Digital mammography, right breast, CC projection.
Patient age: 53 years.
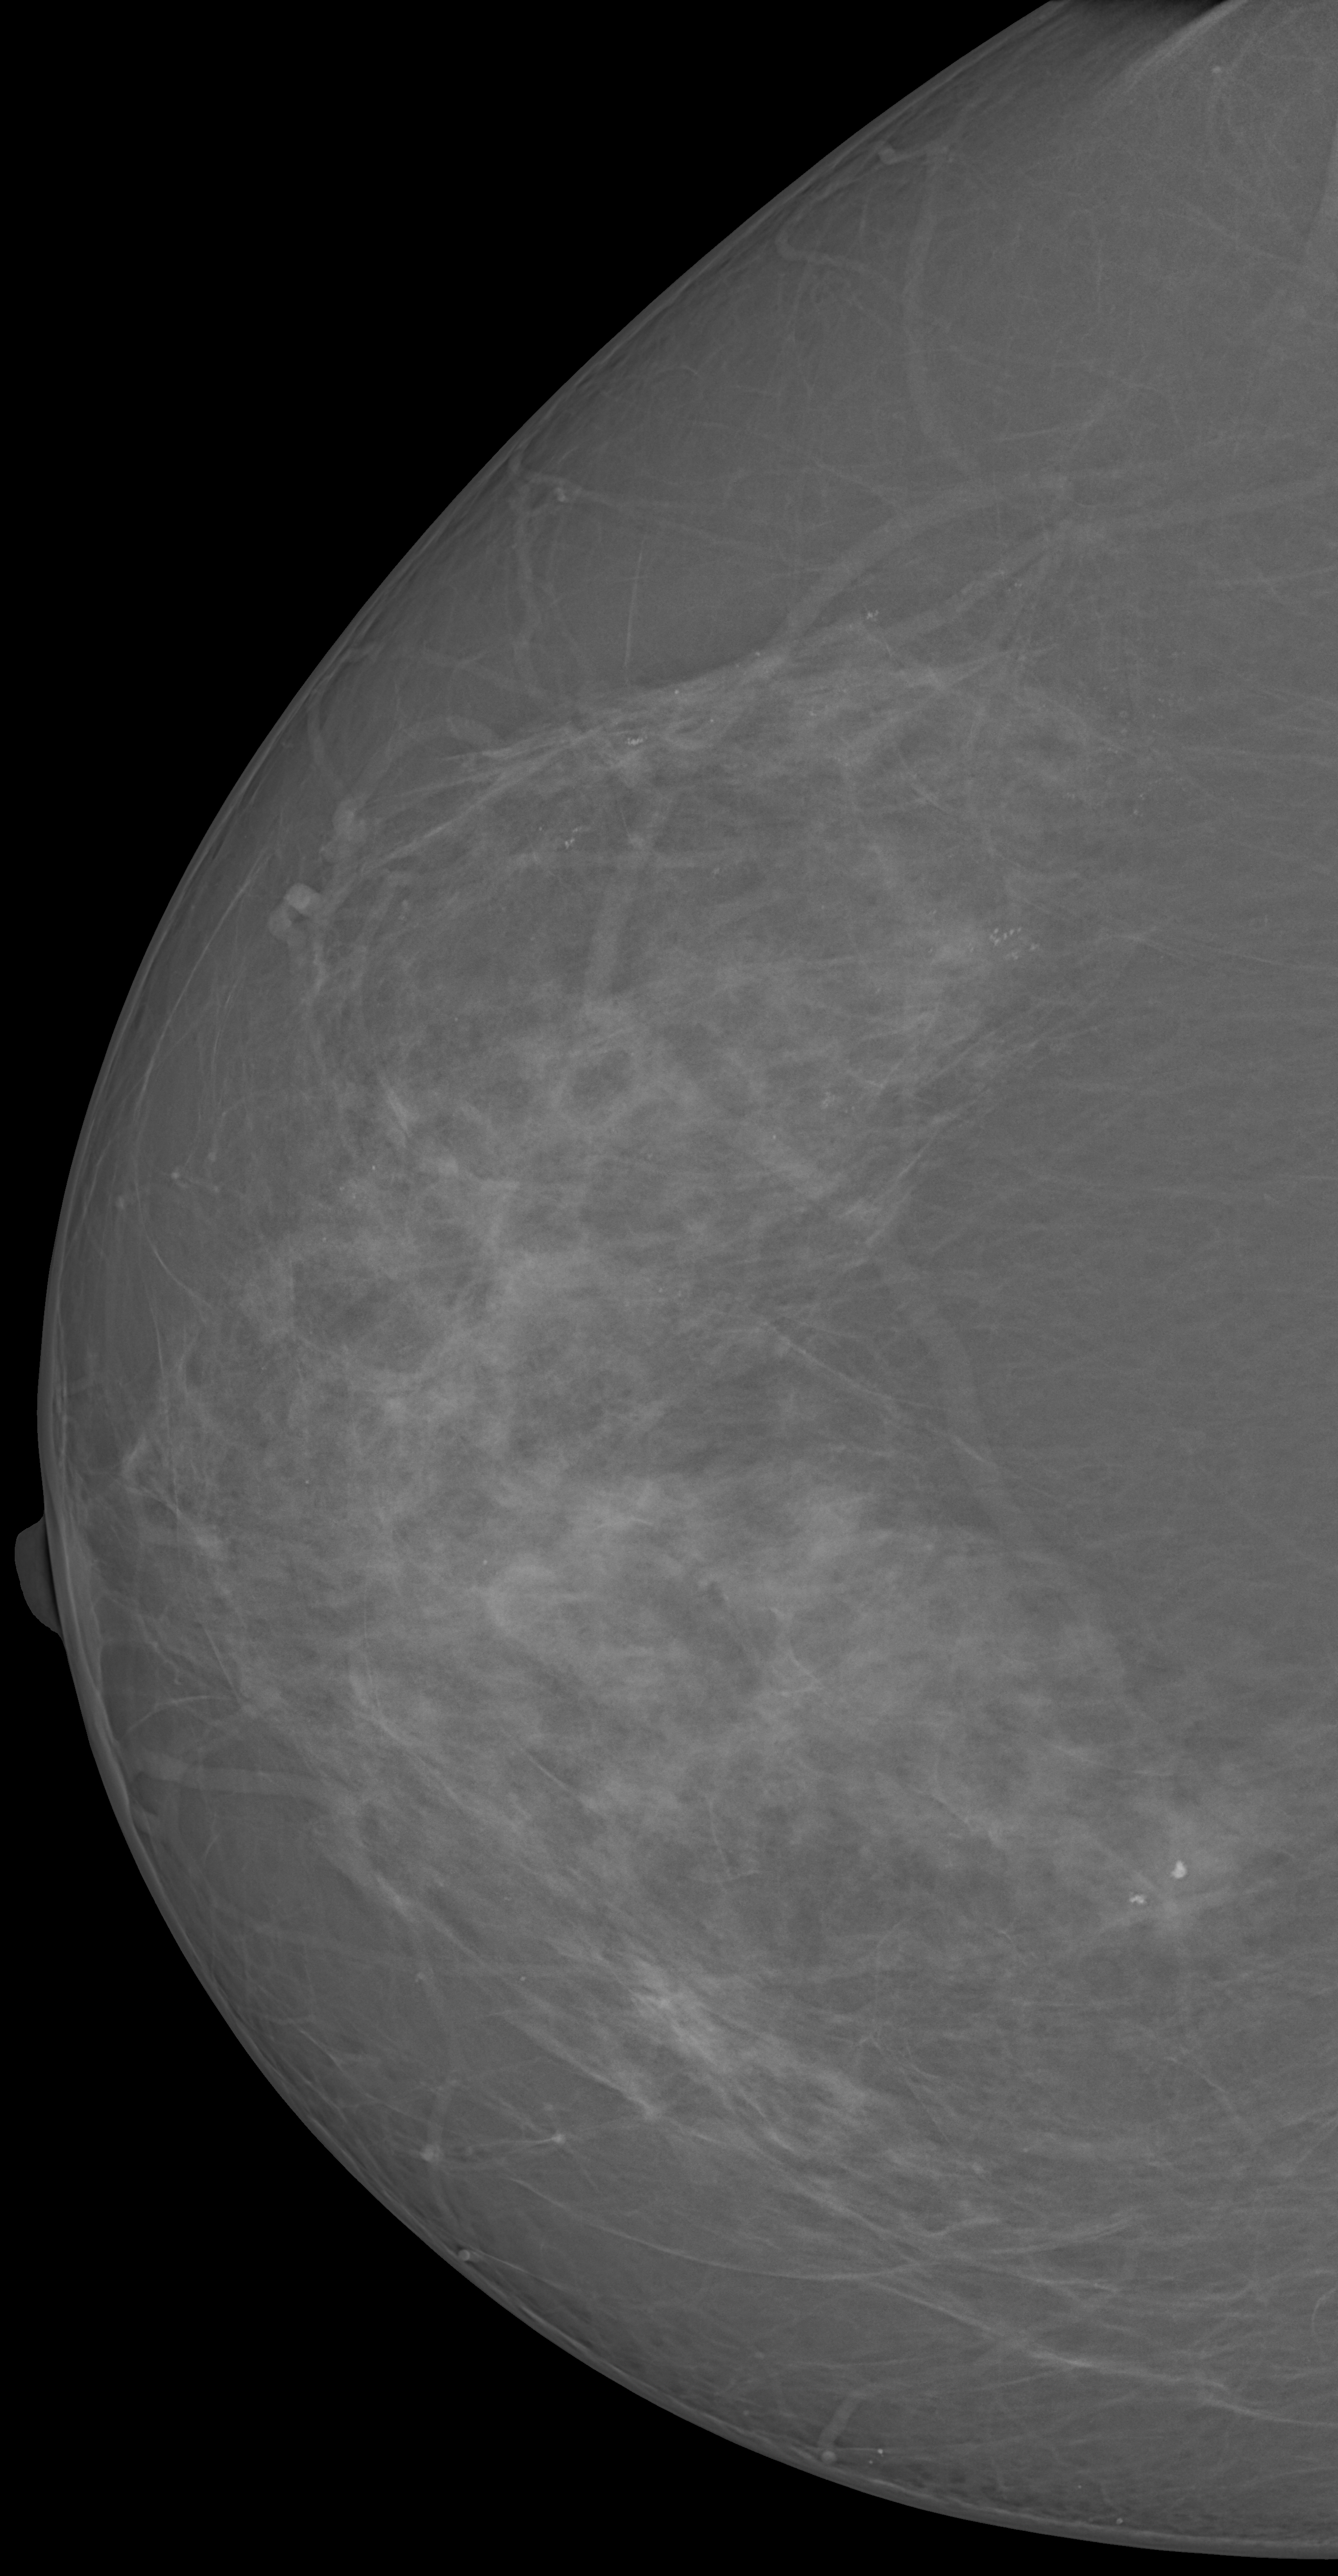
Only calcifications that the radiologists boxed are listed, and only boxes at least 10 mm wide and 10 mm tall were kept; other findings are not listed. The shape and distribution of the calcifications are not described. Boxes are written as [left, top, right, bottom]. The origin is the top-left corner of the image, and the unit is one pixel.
Marked calcifications: [321, 605, 1142, 1362]